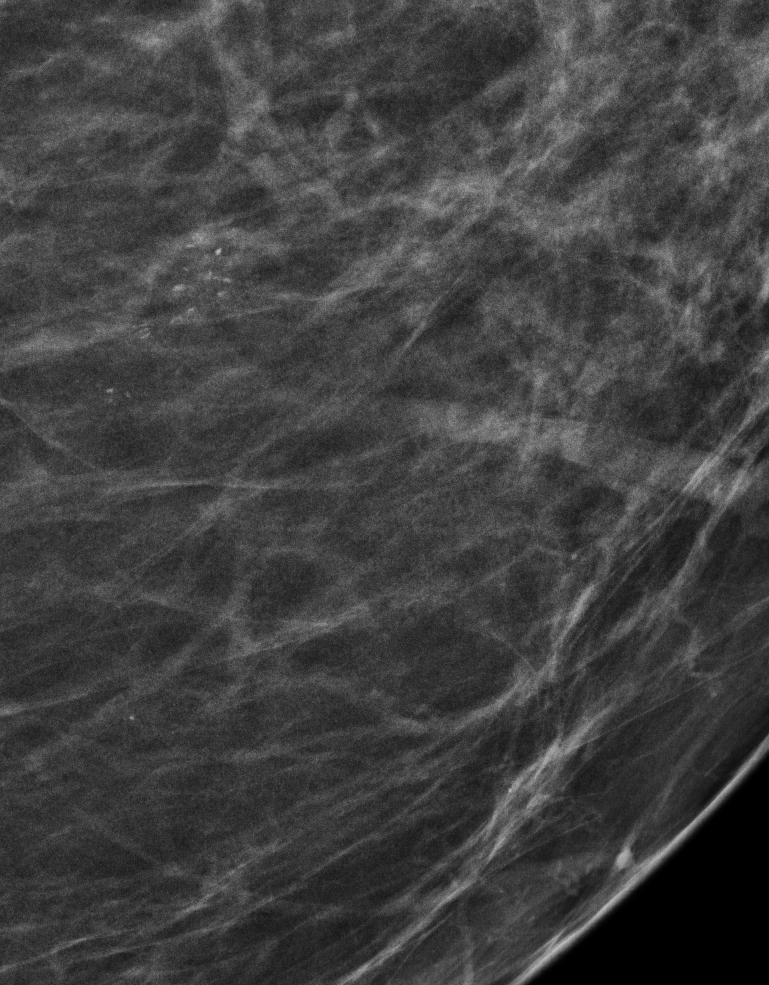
Part of a mammogram, cropped from the full view.
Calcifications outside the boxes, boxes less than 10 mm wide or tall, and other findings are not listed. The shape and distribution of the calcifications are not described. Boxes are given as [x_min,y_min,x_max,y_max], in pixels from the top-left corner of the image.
In the image, one box marks calcifications, at [114,186,279,372].